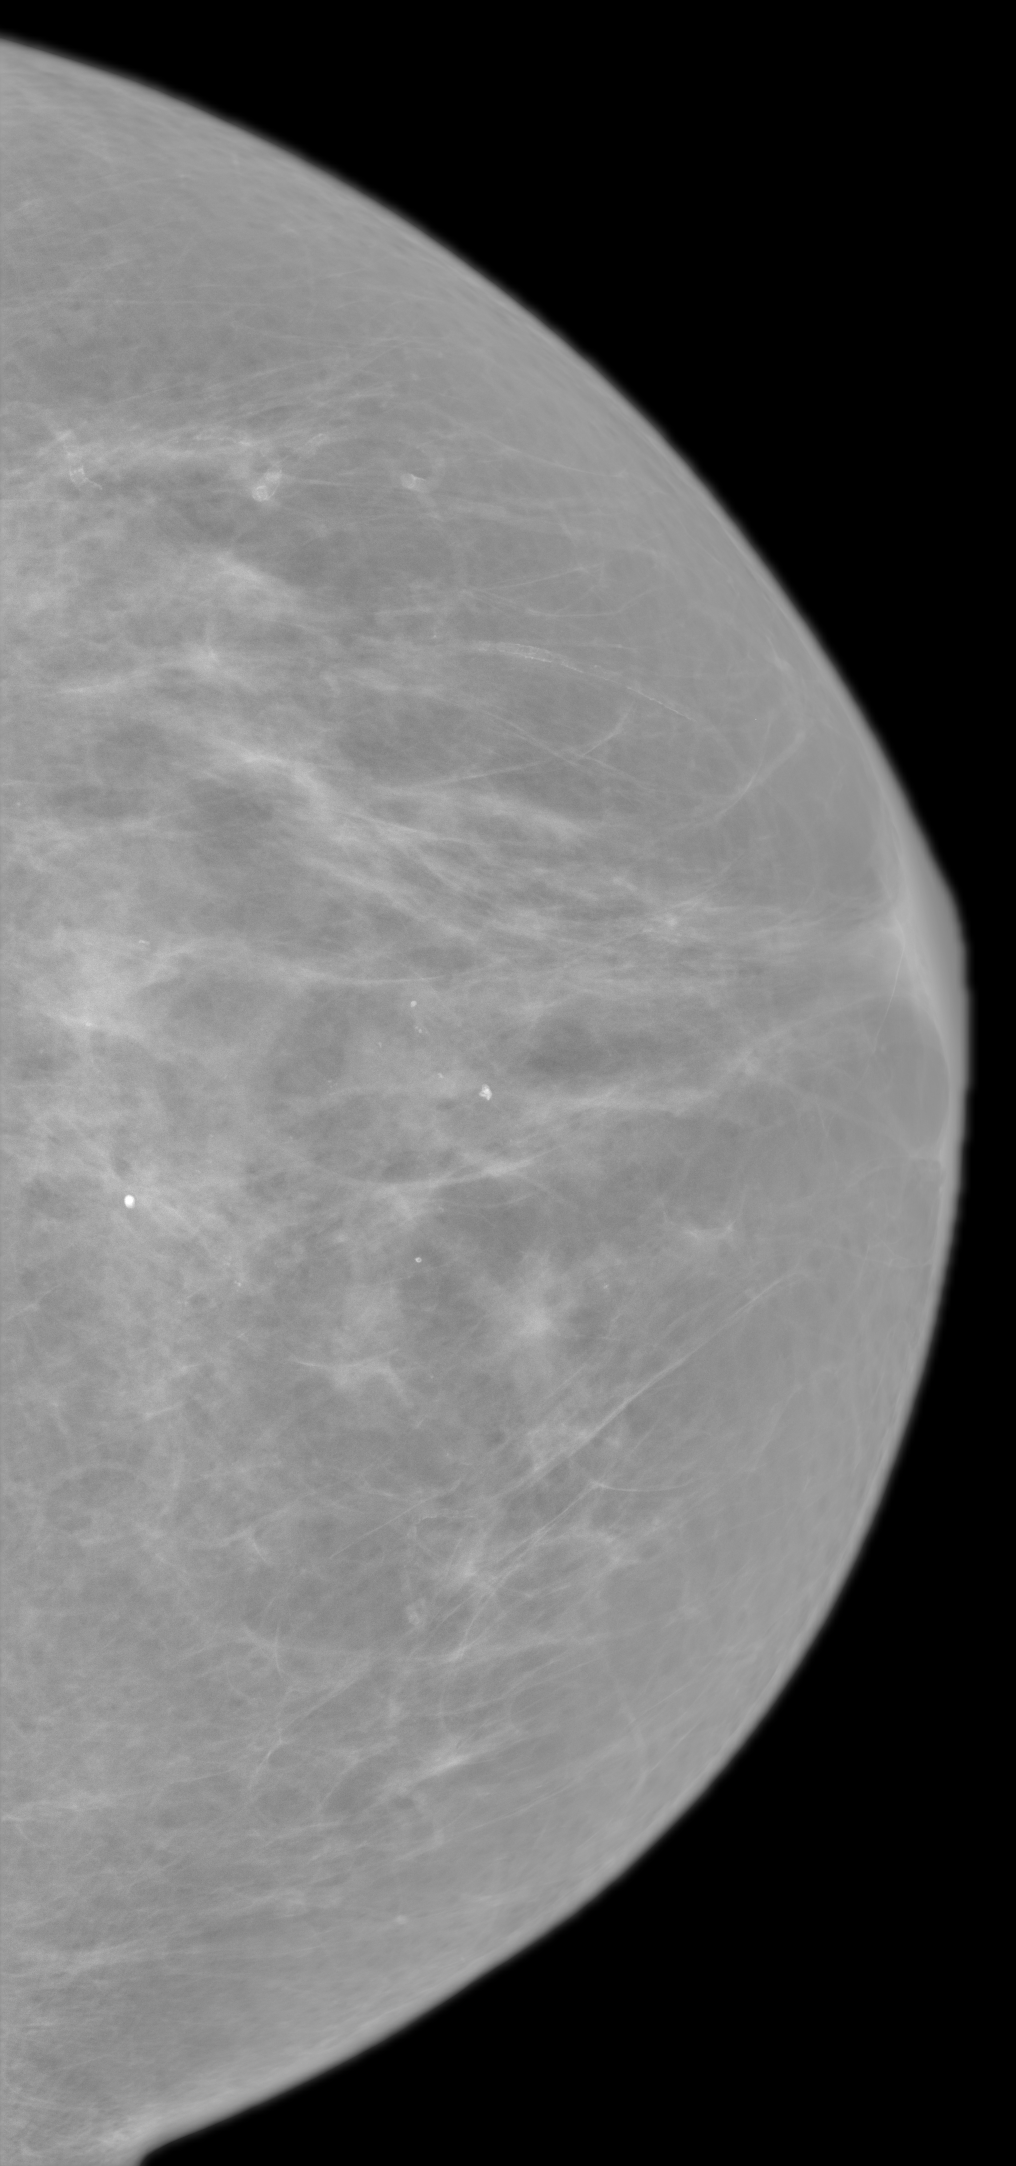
Examination: mammography. Left breast, CC view.
The image comes from a GE system.
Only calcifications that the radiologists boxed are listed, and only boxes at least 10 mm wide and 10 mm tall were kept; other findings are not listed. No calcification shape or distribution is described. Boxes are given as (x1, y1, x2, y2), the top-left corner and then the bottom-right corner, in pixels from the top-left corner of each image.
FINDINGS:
Marked in image 1: calcifications, at (271, 947, 479, 1172).
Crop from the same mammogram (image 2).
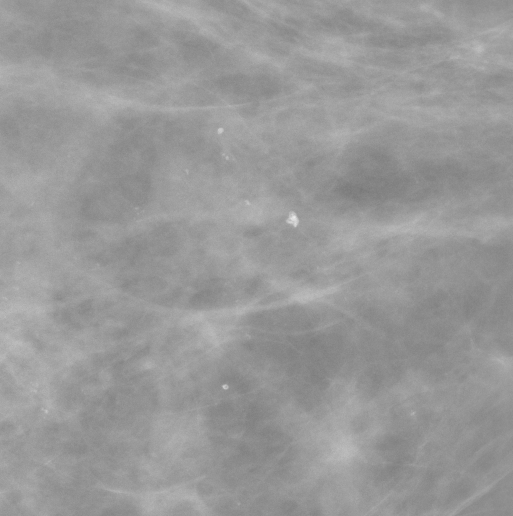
The marked calcifications lie within (78, 74, 286, 299) in image 2.